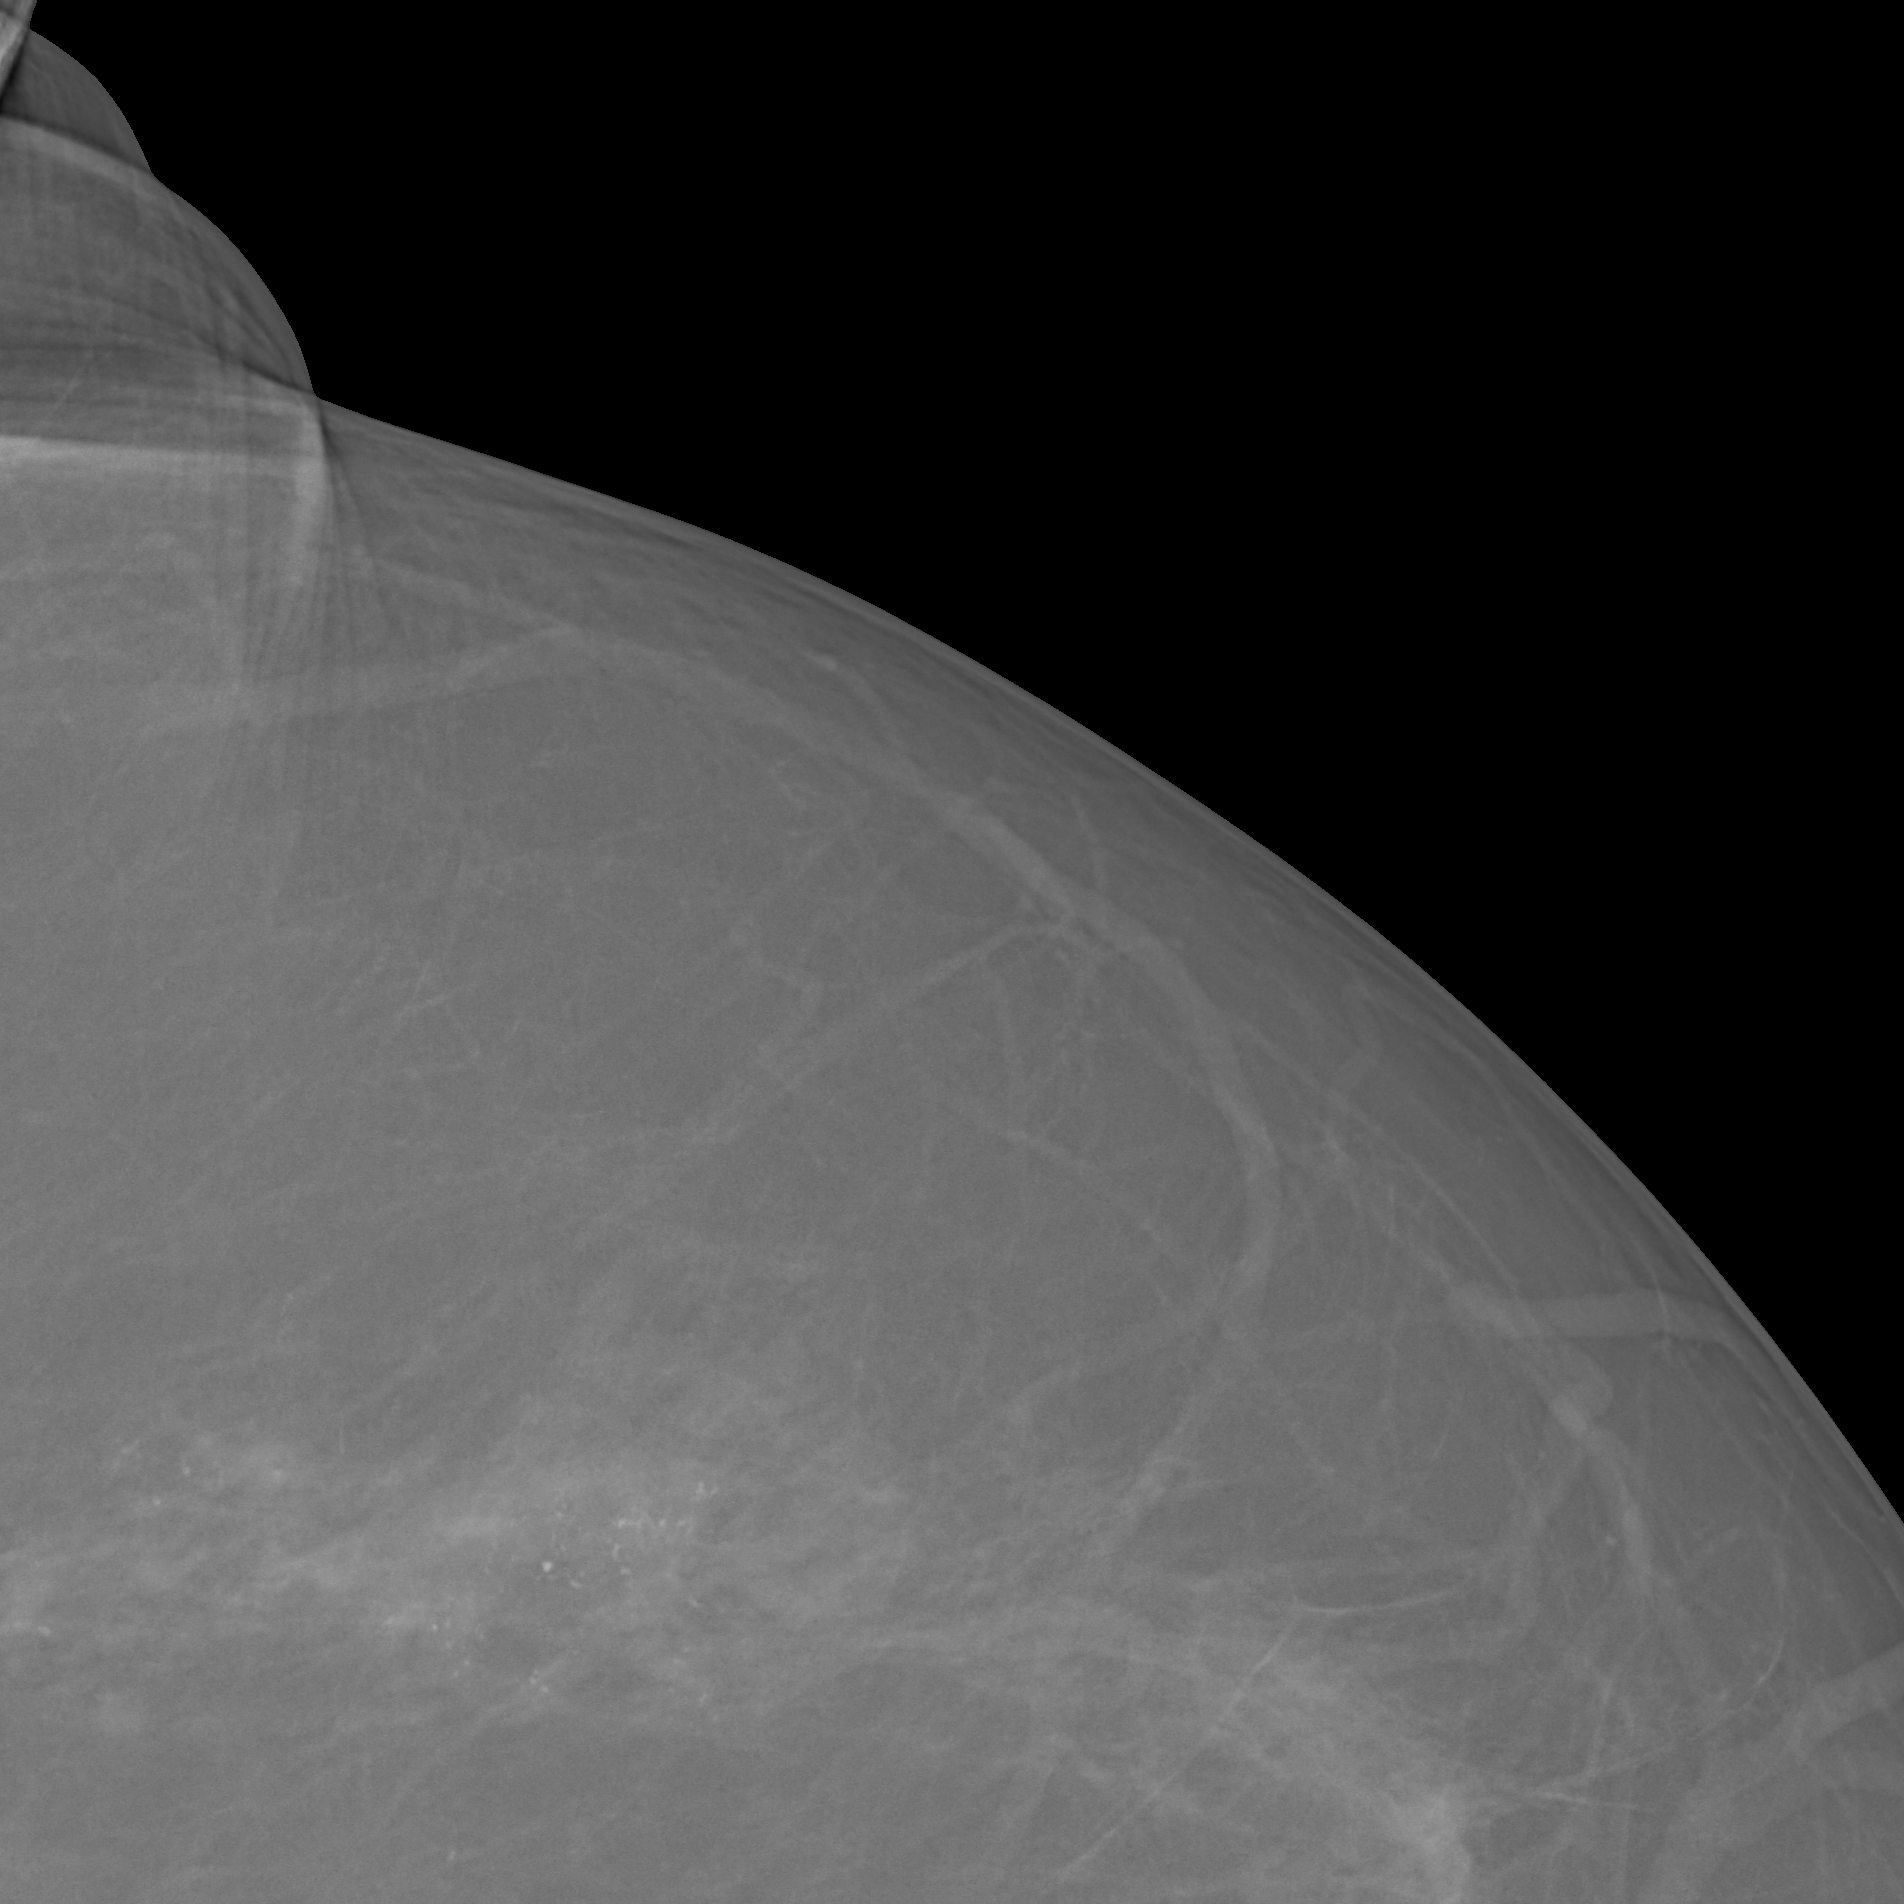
Cropped detail of a digital mammogram.
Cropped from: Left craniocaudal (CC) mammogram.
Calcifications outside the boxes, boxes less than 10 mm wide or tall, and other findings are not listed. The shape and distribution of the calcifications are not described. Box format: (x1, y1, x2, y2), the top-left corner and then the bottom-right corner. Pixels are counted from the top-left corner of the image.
Marked microcalcifications: (123, 1421, 807, 1750)